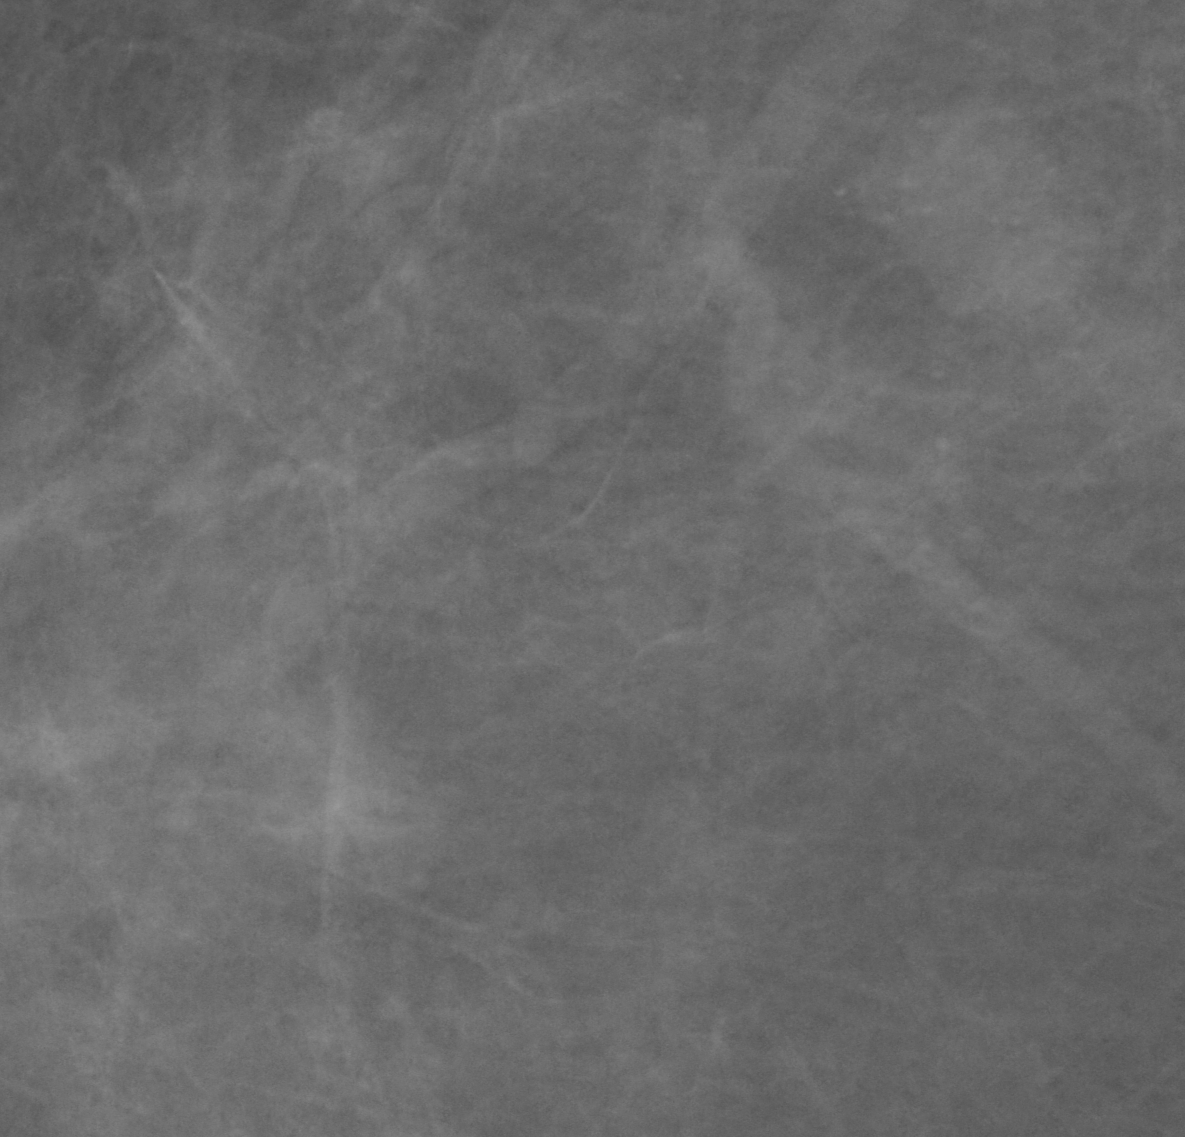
This image is cropped from a mammogram.
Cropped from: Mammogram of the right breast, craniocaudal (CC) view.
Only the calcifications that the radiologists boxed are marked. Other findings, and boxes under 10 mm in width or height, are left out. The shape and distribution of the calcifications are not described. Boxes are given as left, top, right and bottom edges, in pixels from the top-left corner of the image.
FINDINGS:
In the image, one box marks calcifications, at {"left": 830, "top": 83, "right": 1106, "bottom": 338}.